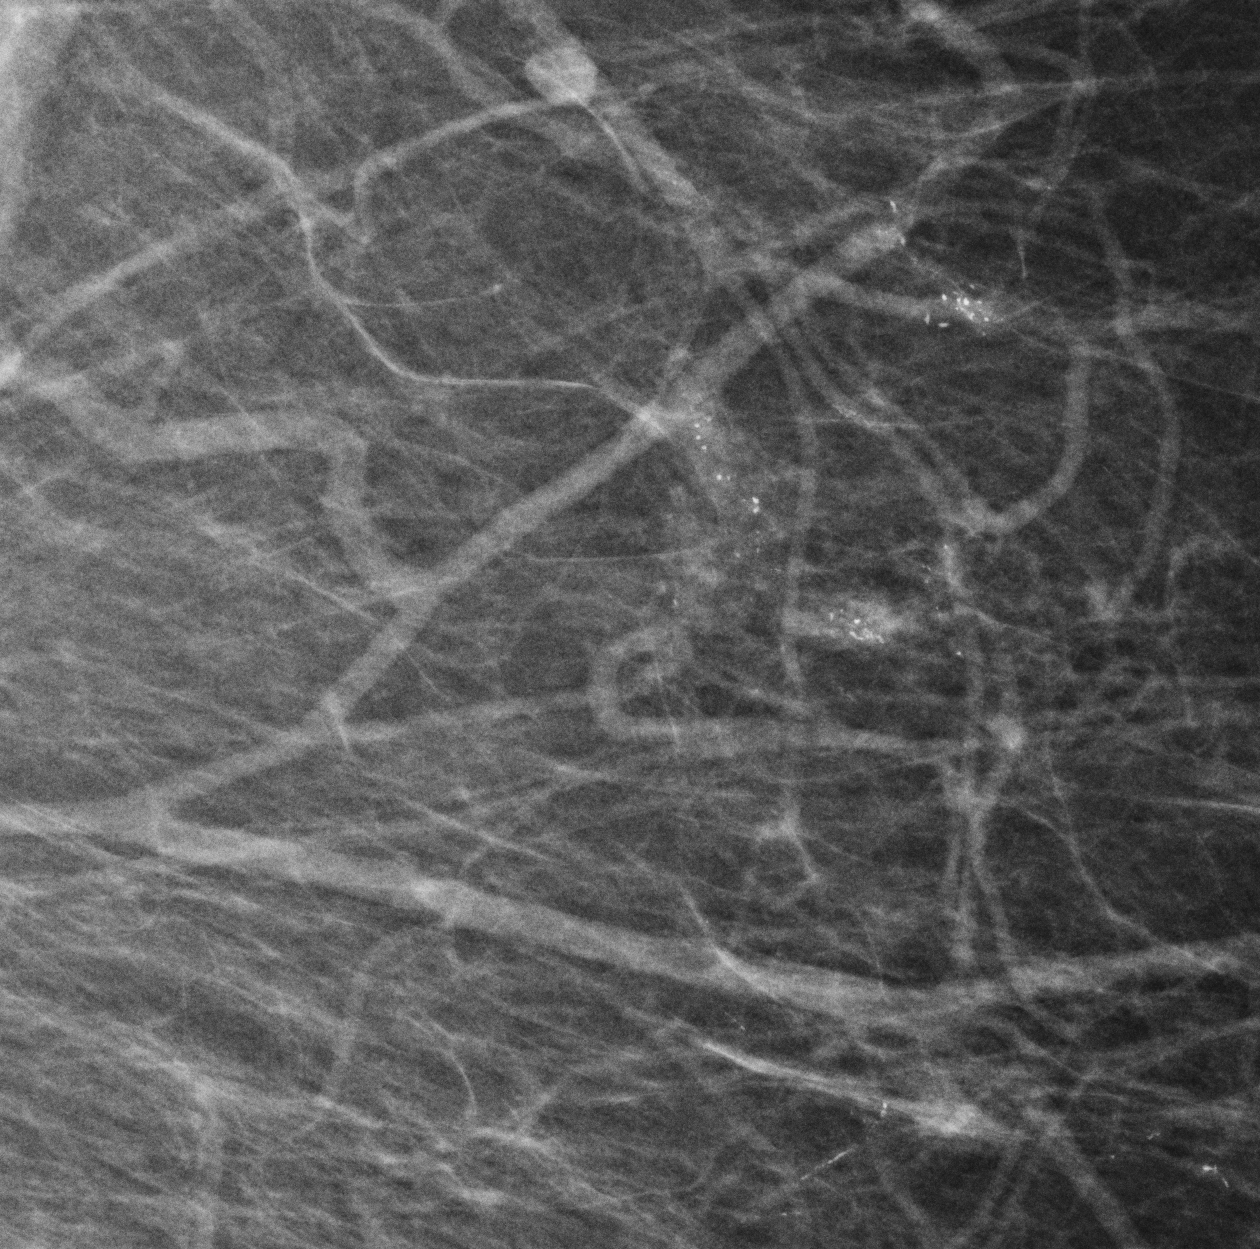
Close-up crop from a mammogram.
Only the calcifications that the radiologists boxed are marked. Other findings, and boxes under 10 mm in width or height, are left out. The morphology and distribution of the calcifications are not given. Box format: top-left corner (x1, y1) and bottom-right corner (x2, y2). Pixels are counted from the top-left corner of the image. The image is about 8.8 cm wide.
The radiologists marked calcifications: (x1=641, y1=330, x2=910, y2=654) and (x1=854, y1=170, x2=1032, y2=341).
The boxes measure about 19 x 23 mm and 12 x 12 mm (width x height).